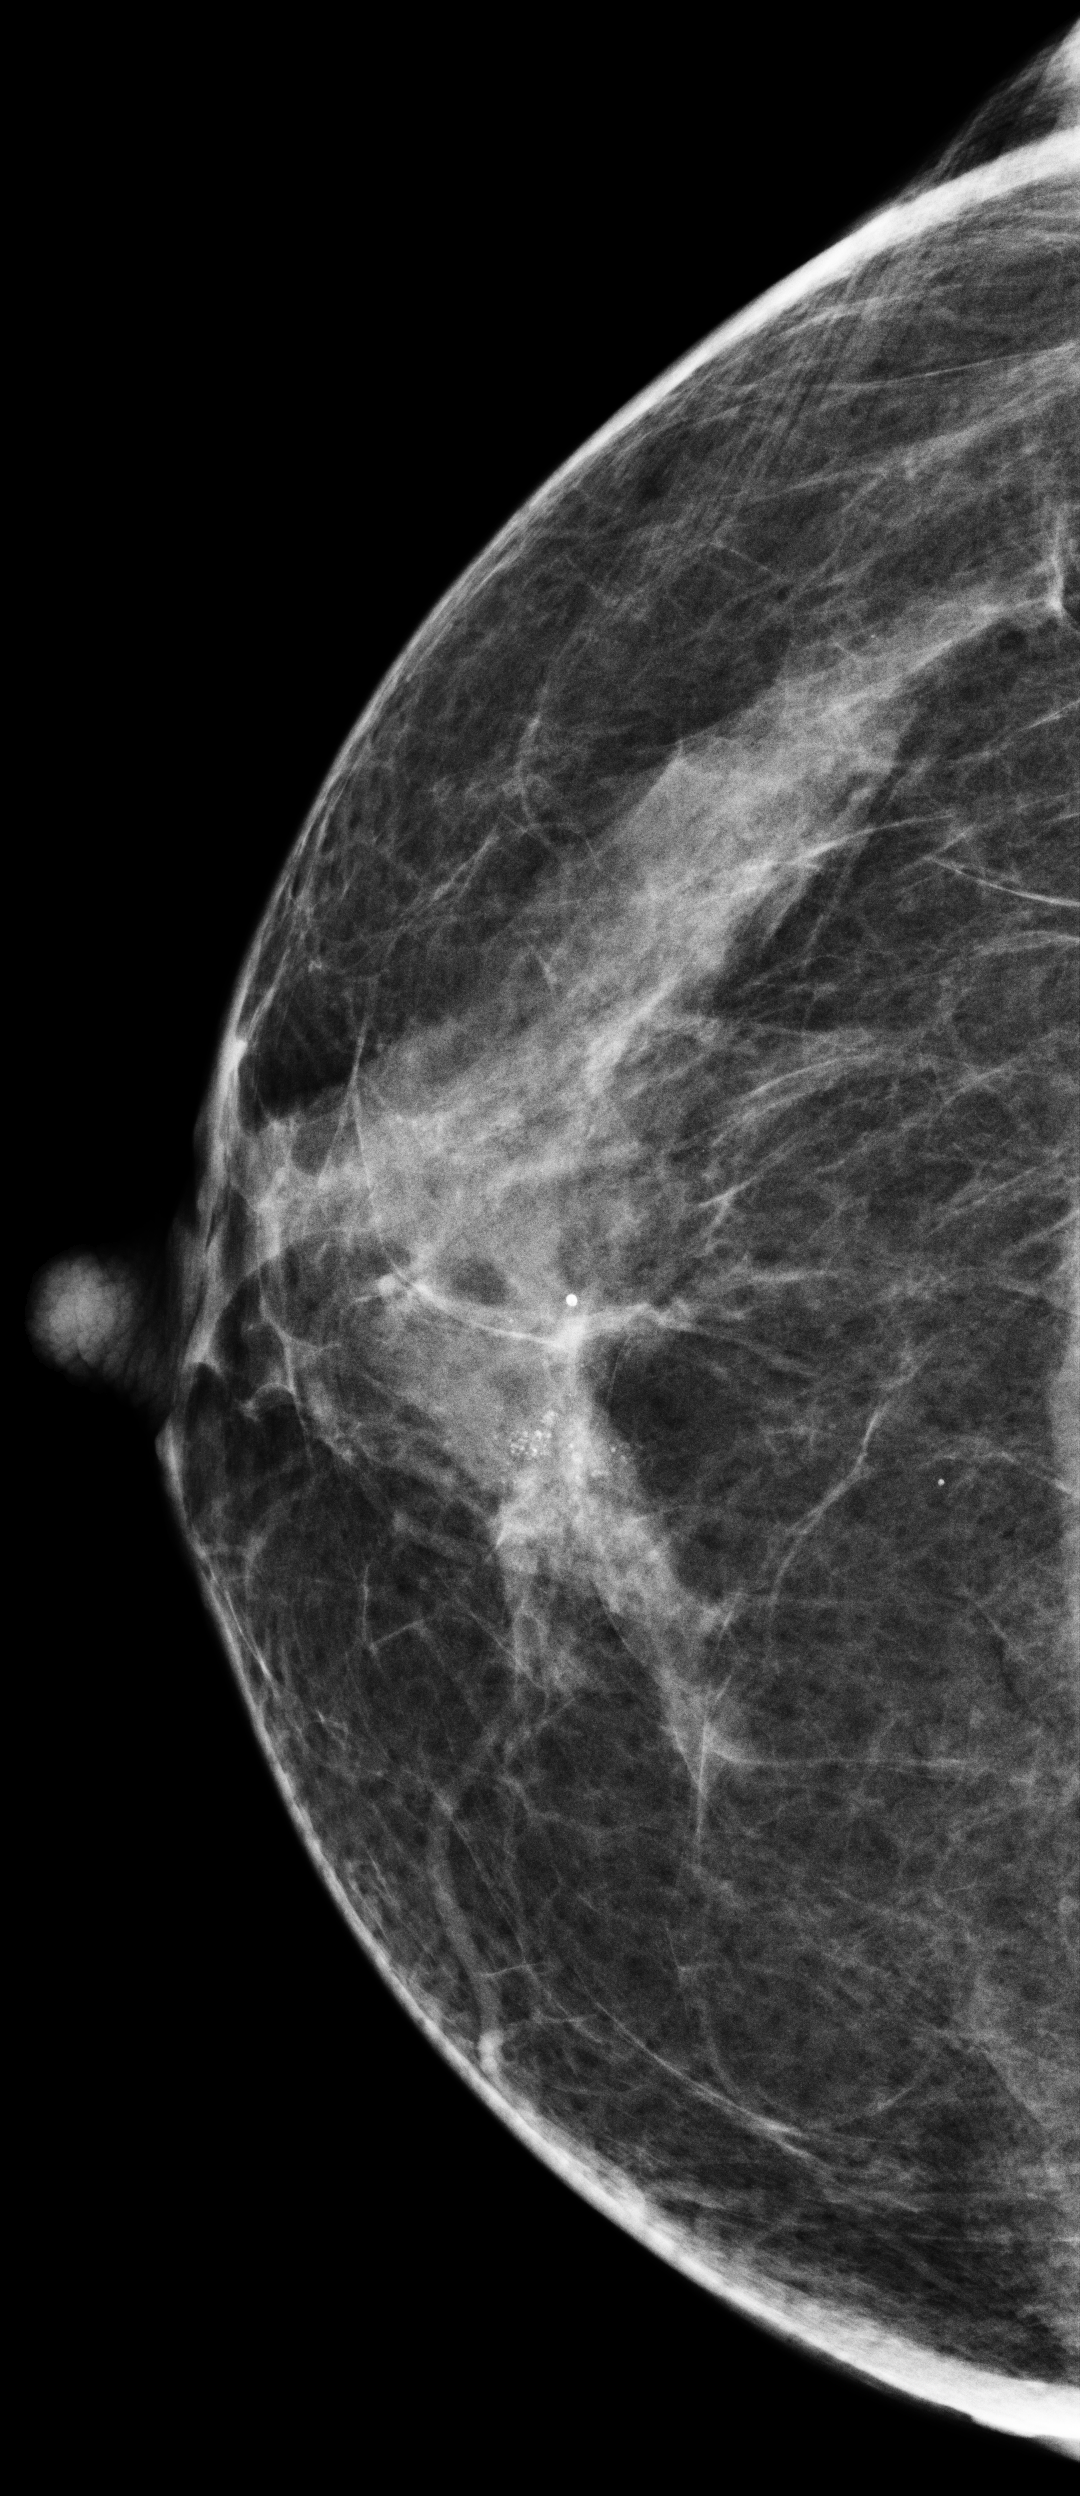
Mammogram of the right breast, CC view.
Acquired on a Hologic unit.
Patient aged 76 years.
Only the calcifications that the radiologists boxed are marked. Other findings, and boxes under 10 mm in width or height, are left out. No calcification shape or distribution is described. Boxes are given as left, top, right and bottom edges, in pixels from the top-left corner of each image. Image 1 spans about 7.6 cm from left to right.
In image 1, one box marks microcalcifications, at {"left": 437, "top": 1390, "right": 662, "bottom": 1557}.
Size of the box: about 16 x 12 mm (width x height).
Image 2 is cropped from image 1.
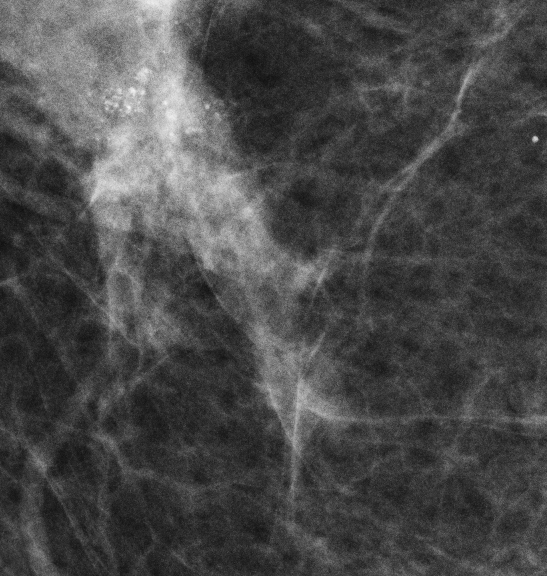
In image 2, the box around the marked calcifications lies at {"left": 31, "top": 47, "right": 256, "bottom": 214}.